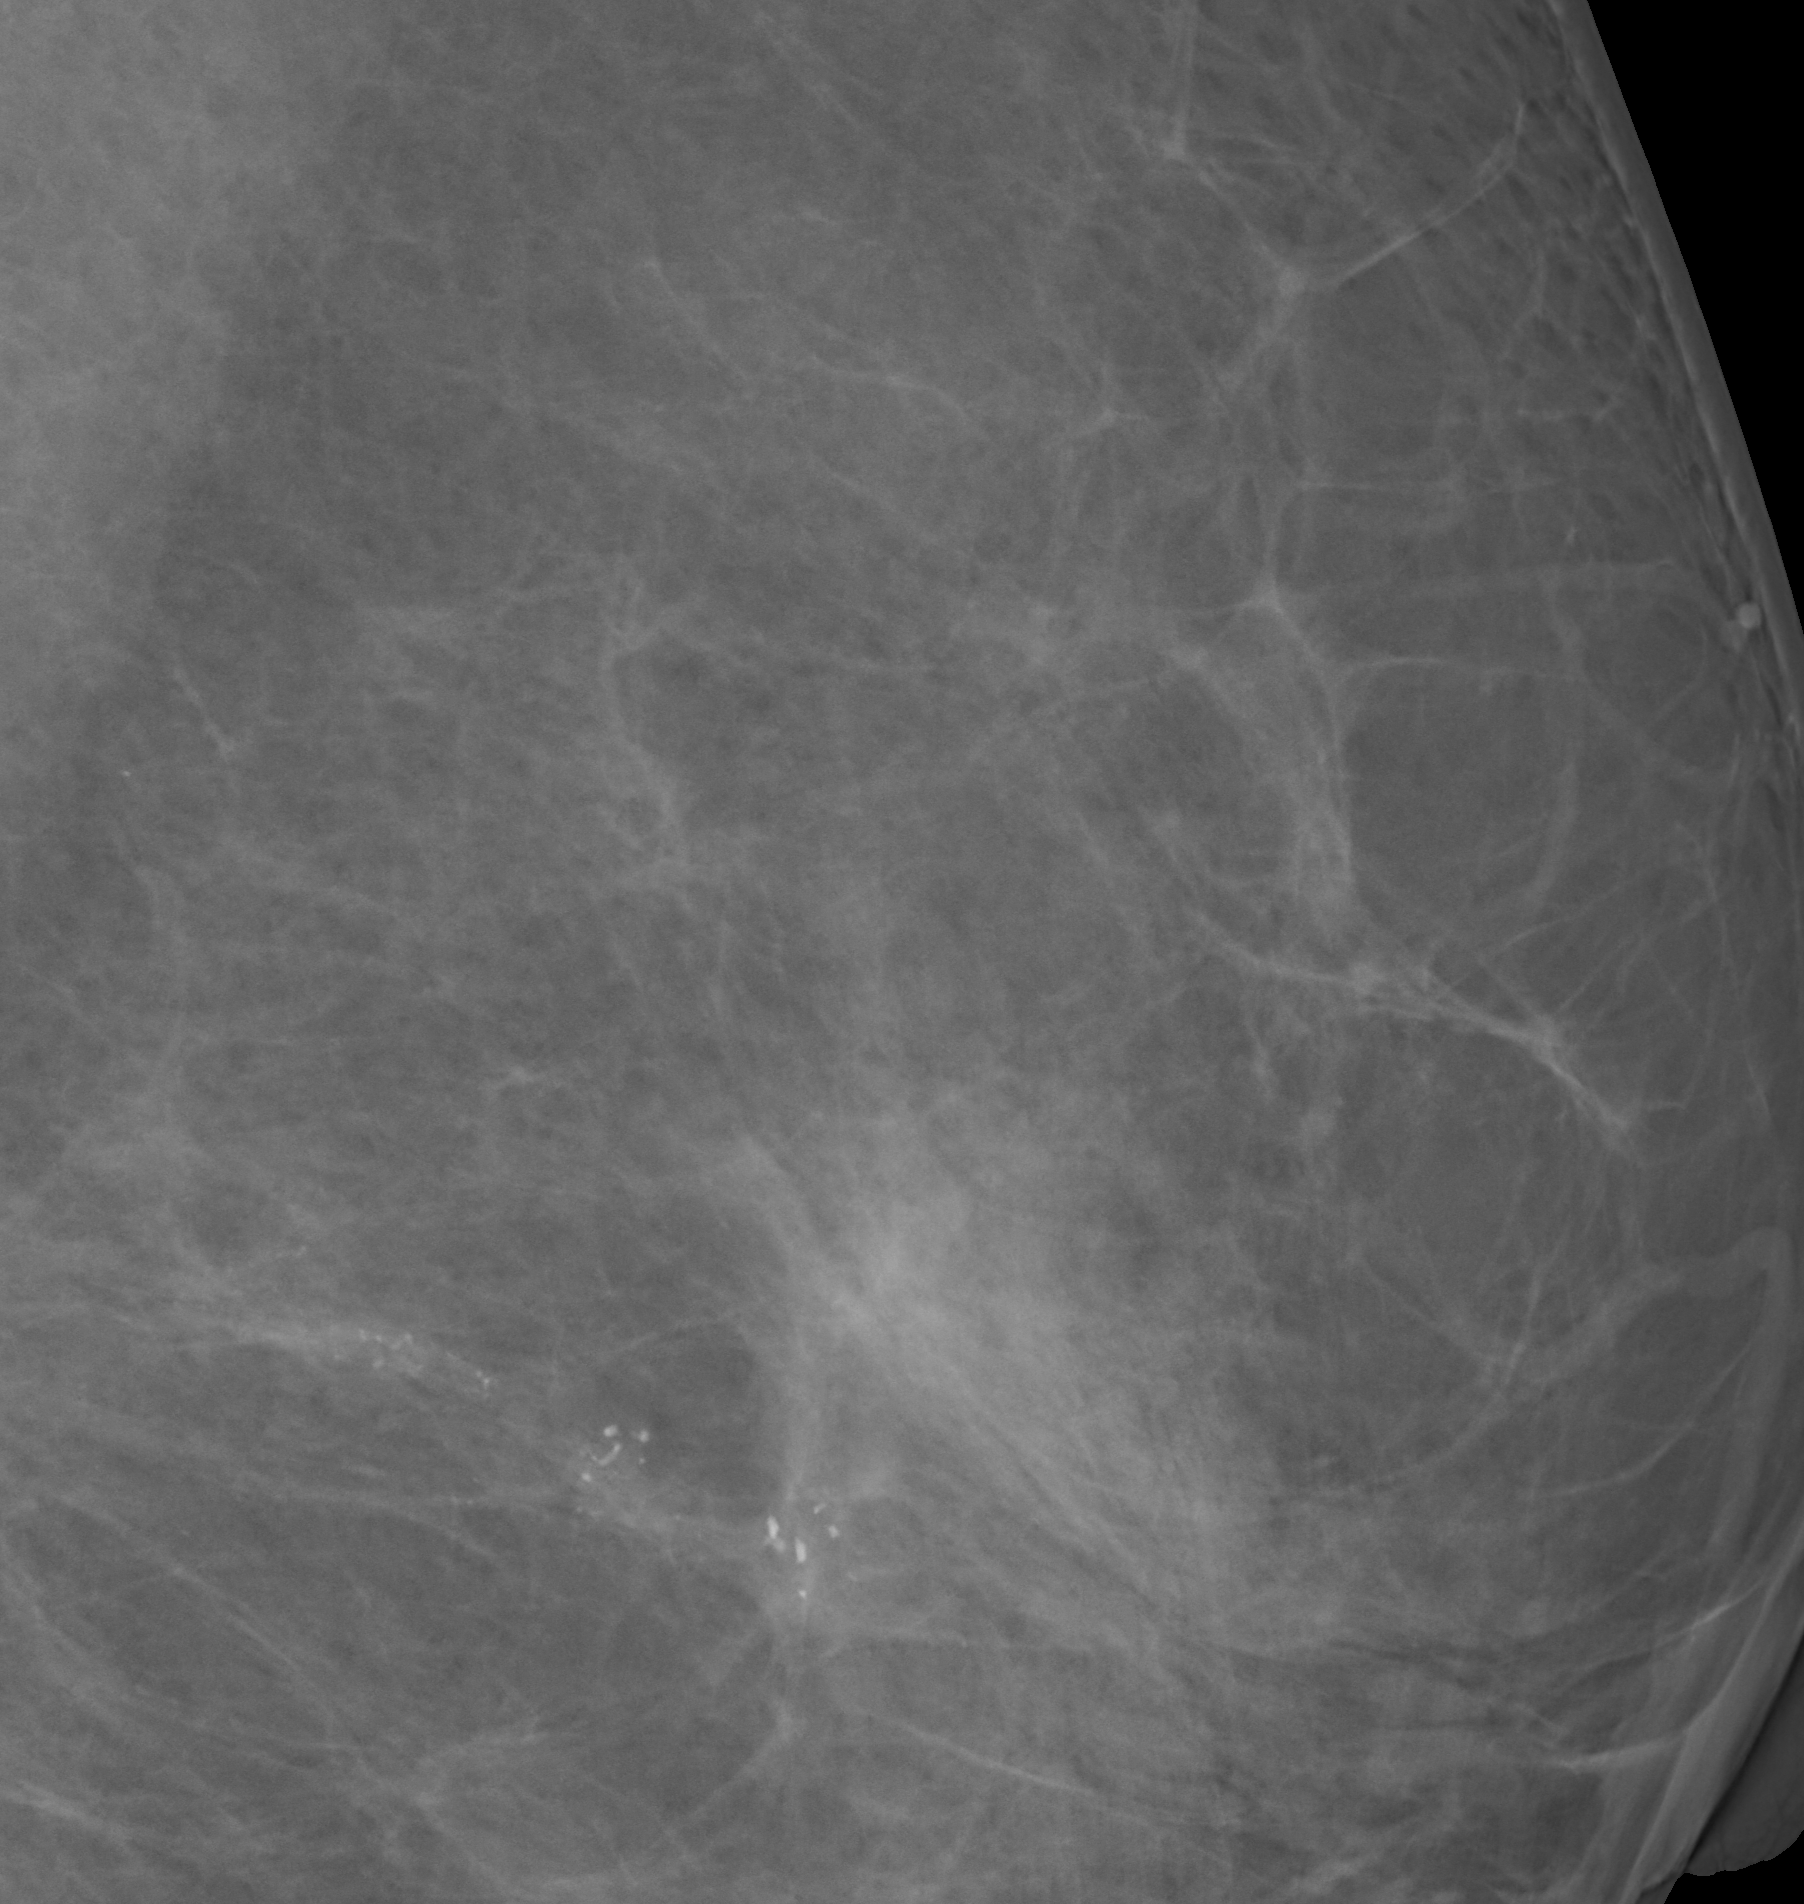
This image is cropped from a mammogram.
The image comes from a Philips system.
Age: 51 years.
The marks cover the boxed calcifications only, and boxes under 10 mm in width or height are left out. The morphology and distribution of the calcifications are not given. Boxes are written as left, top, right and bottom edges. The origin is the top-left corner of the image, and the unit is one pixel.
{"finding": "calcifications", "boxes": [{"left": 261, "top": 1304, "right": 880, "bottom": 1654}]}